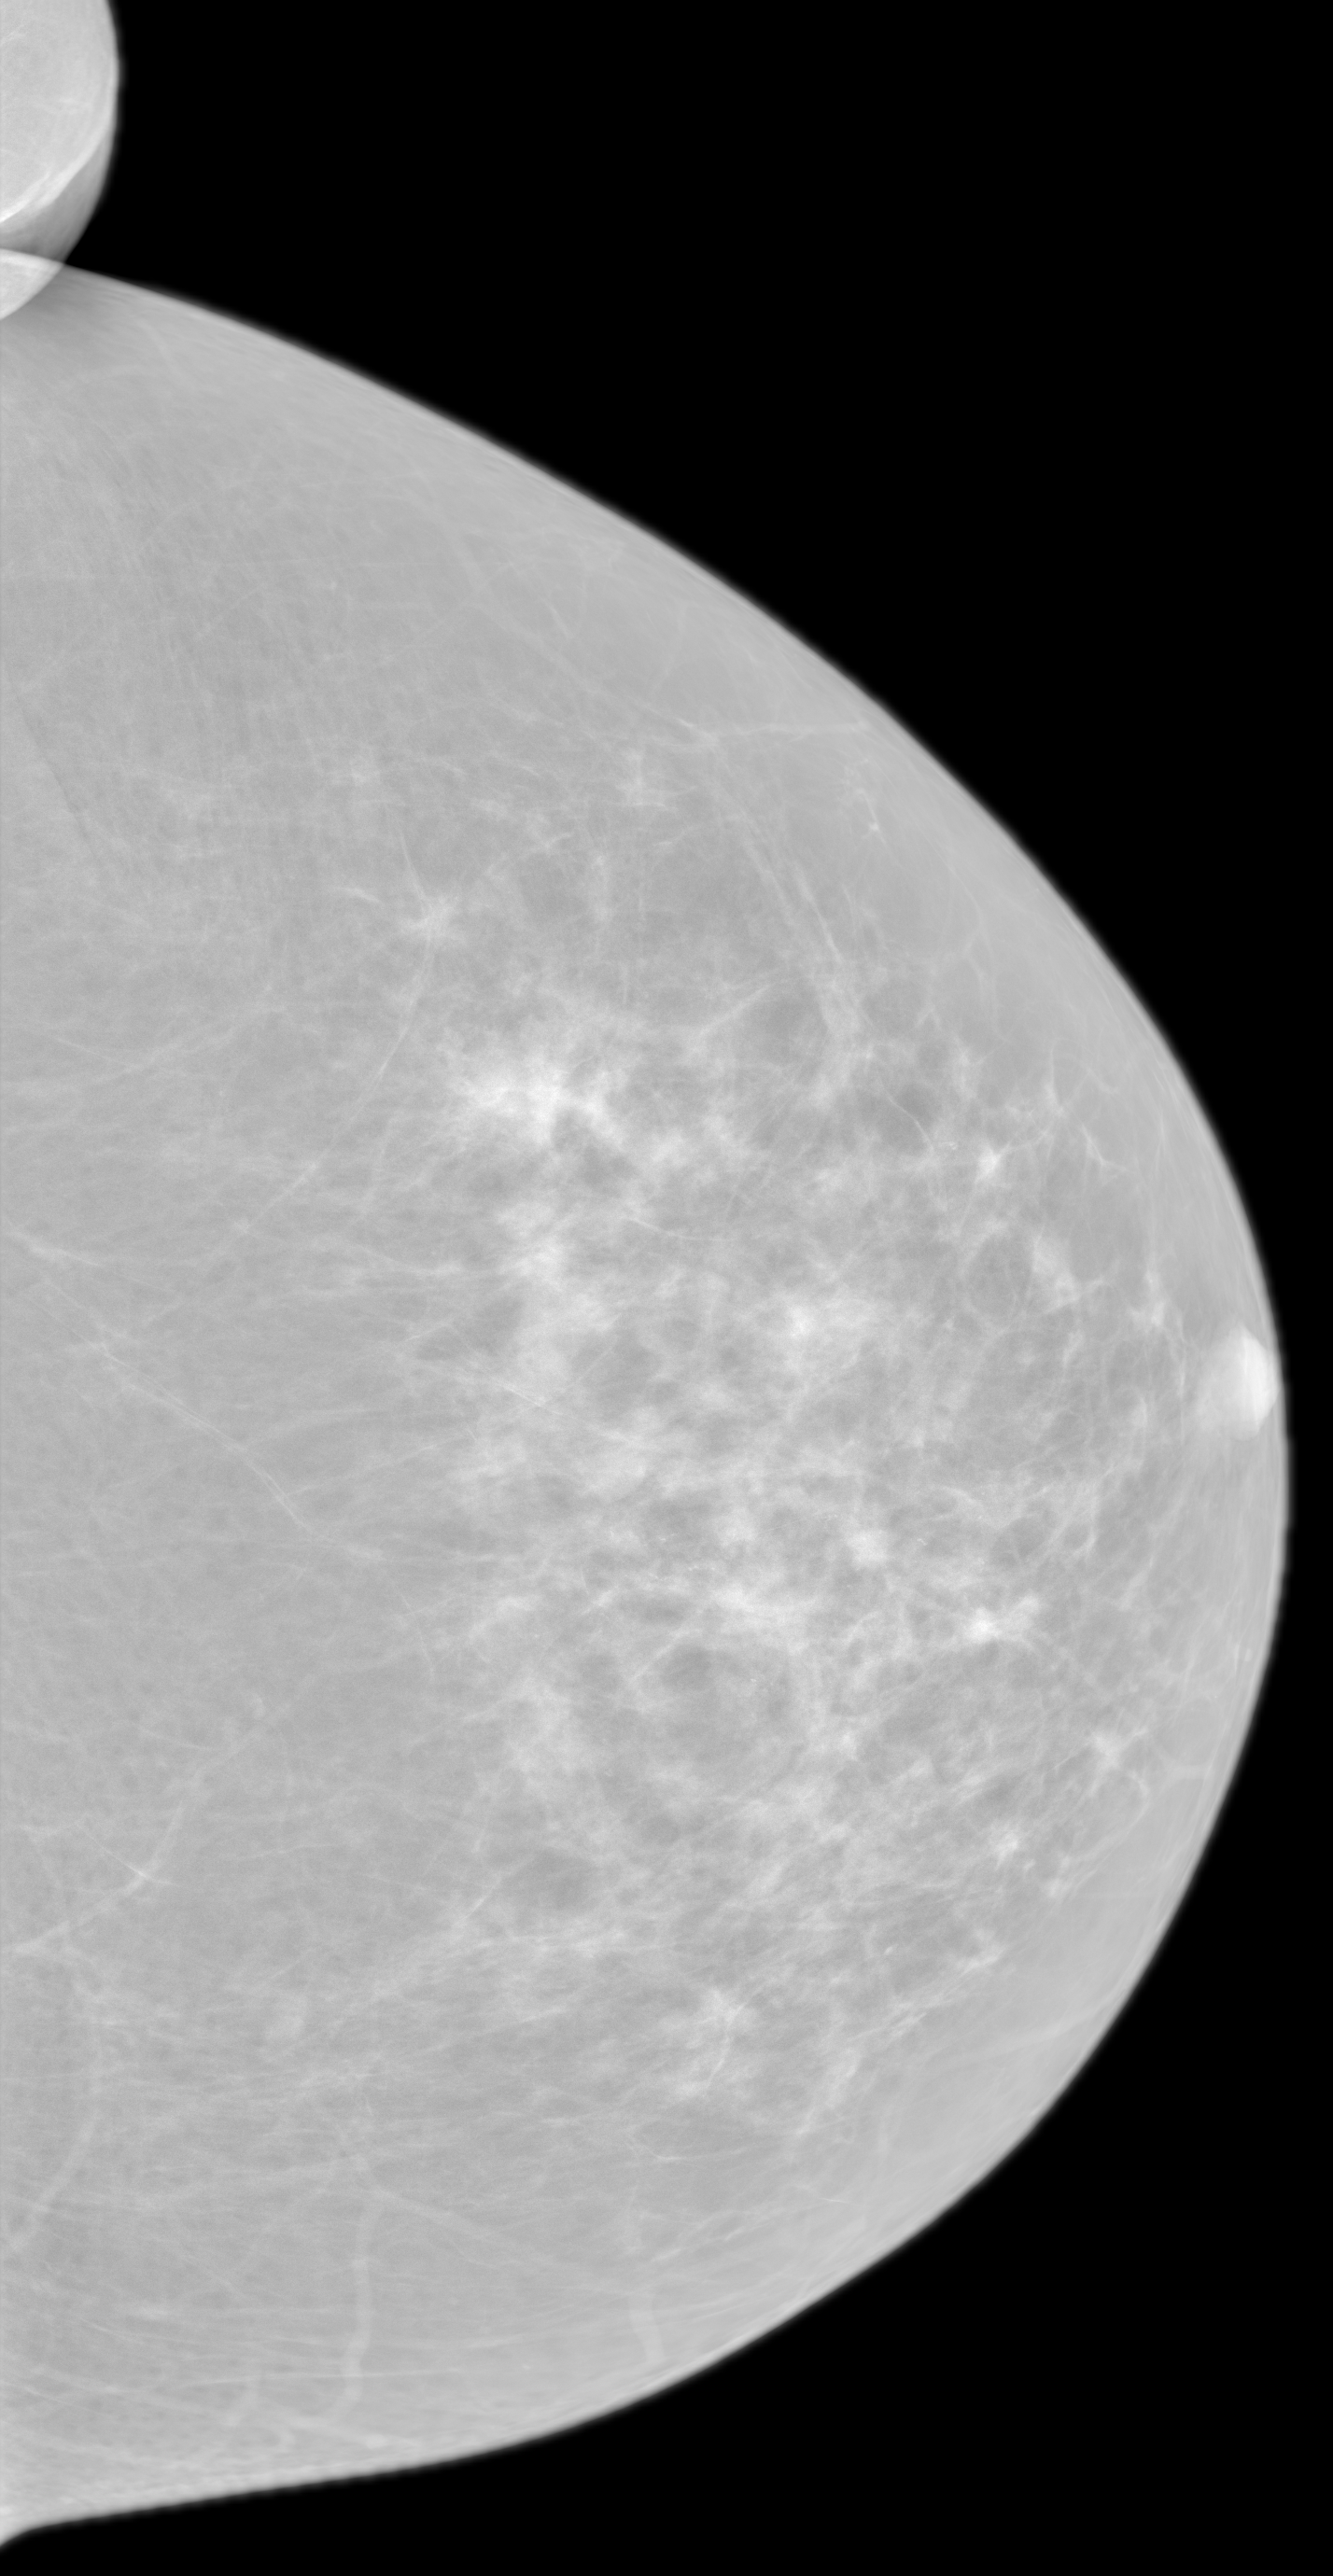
Examination: mammography. Left breast, craniocaudal view.
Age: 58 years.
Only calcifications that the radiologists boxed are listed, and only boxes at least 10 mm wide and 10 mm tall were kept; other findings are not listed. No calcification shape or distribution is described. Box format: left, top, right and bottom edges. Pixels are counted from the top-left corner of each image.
Calcifications are marked in image 1 (one box): (left=514, top=1463, right=1028, bottom=1752).
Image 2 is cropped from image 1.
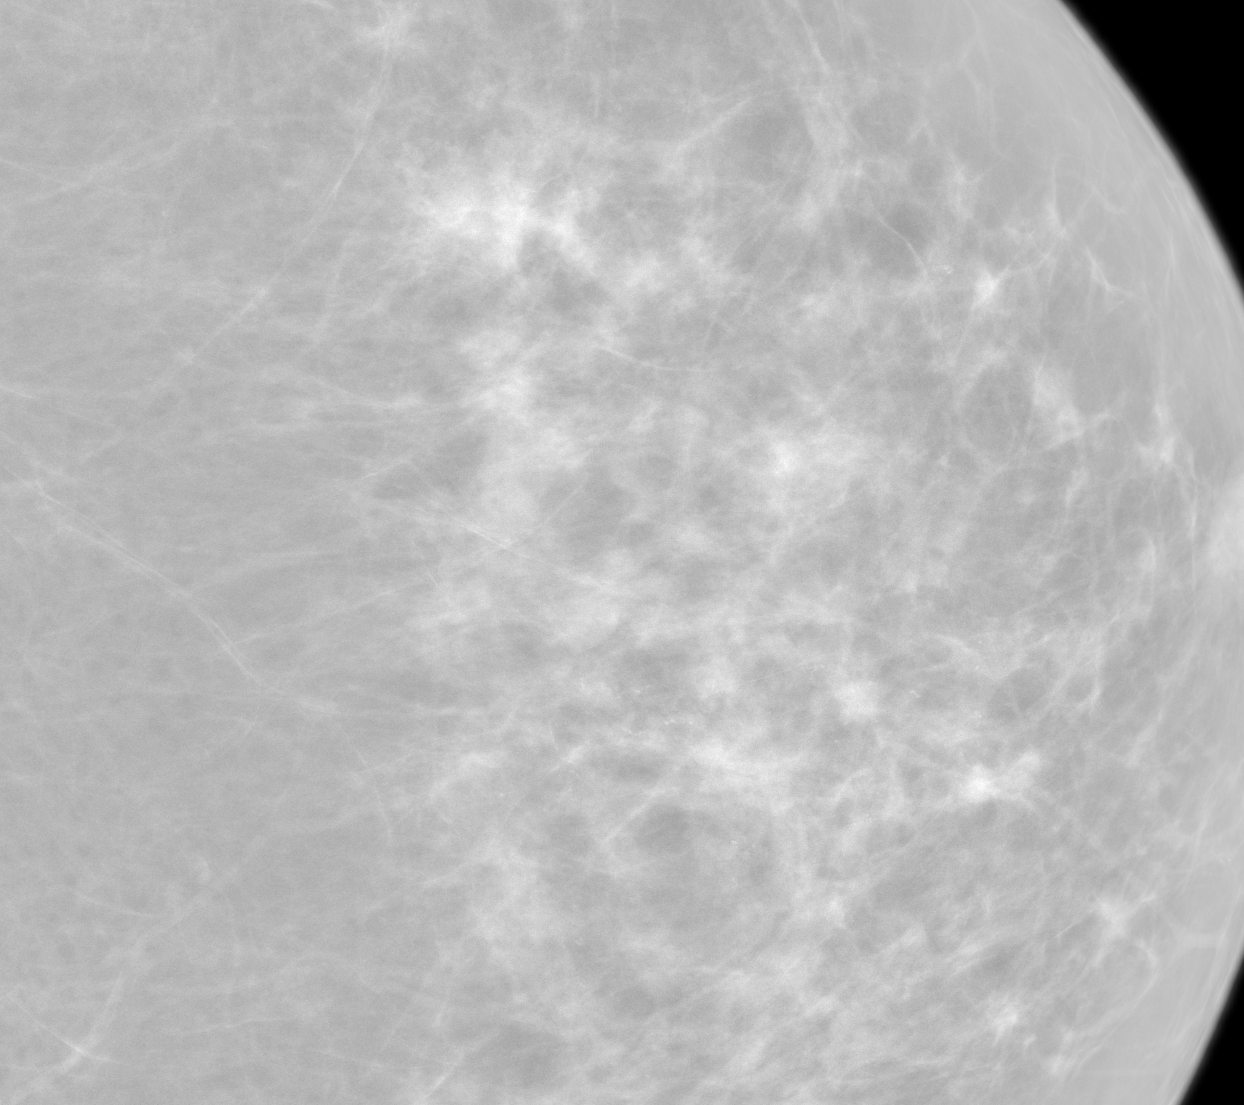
In image 2, the box around the marked calcifications lies at (left=478, top=610, right=1028, bottom=919).